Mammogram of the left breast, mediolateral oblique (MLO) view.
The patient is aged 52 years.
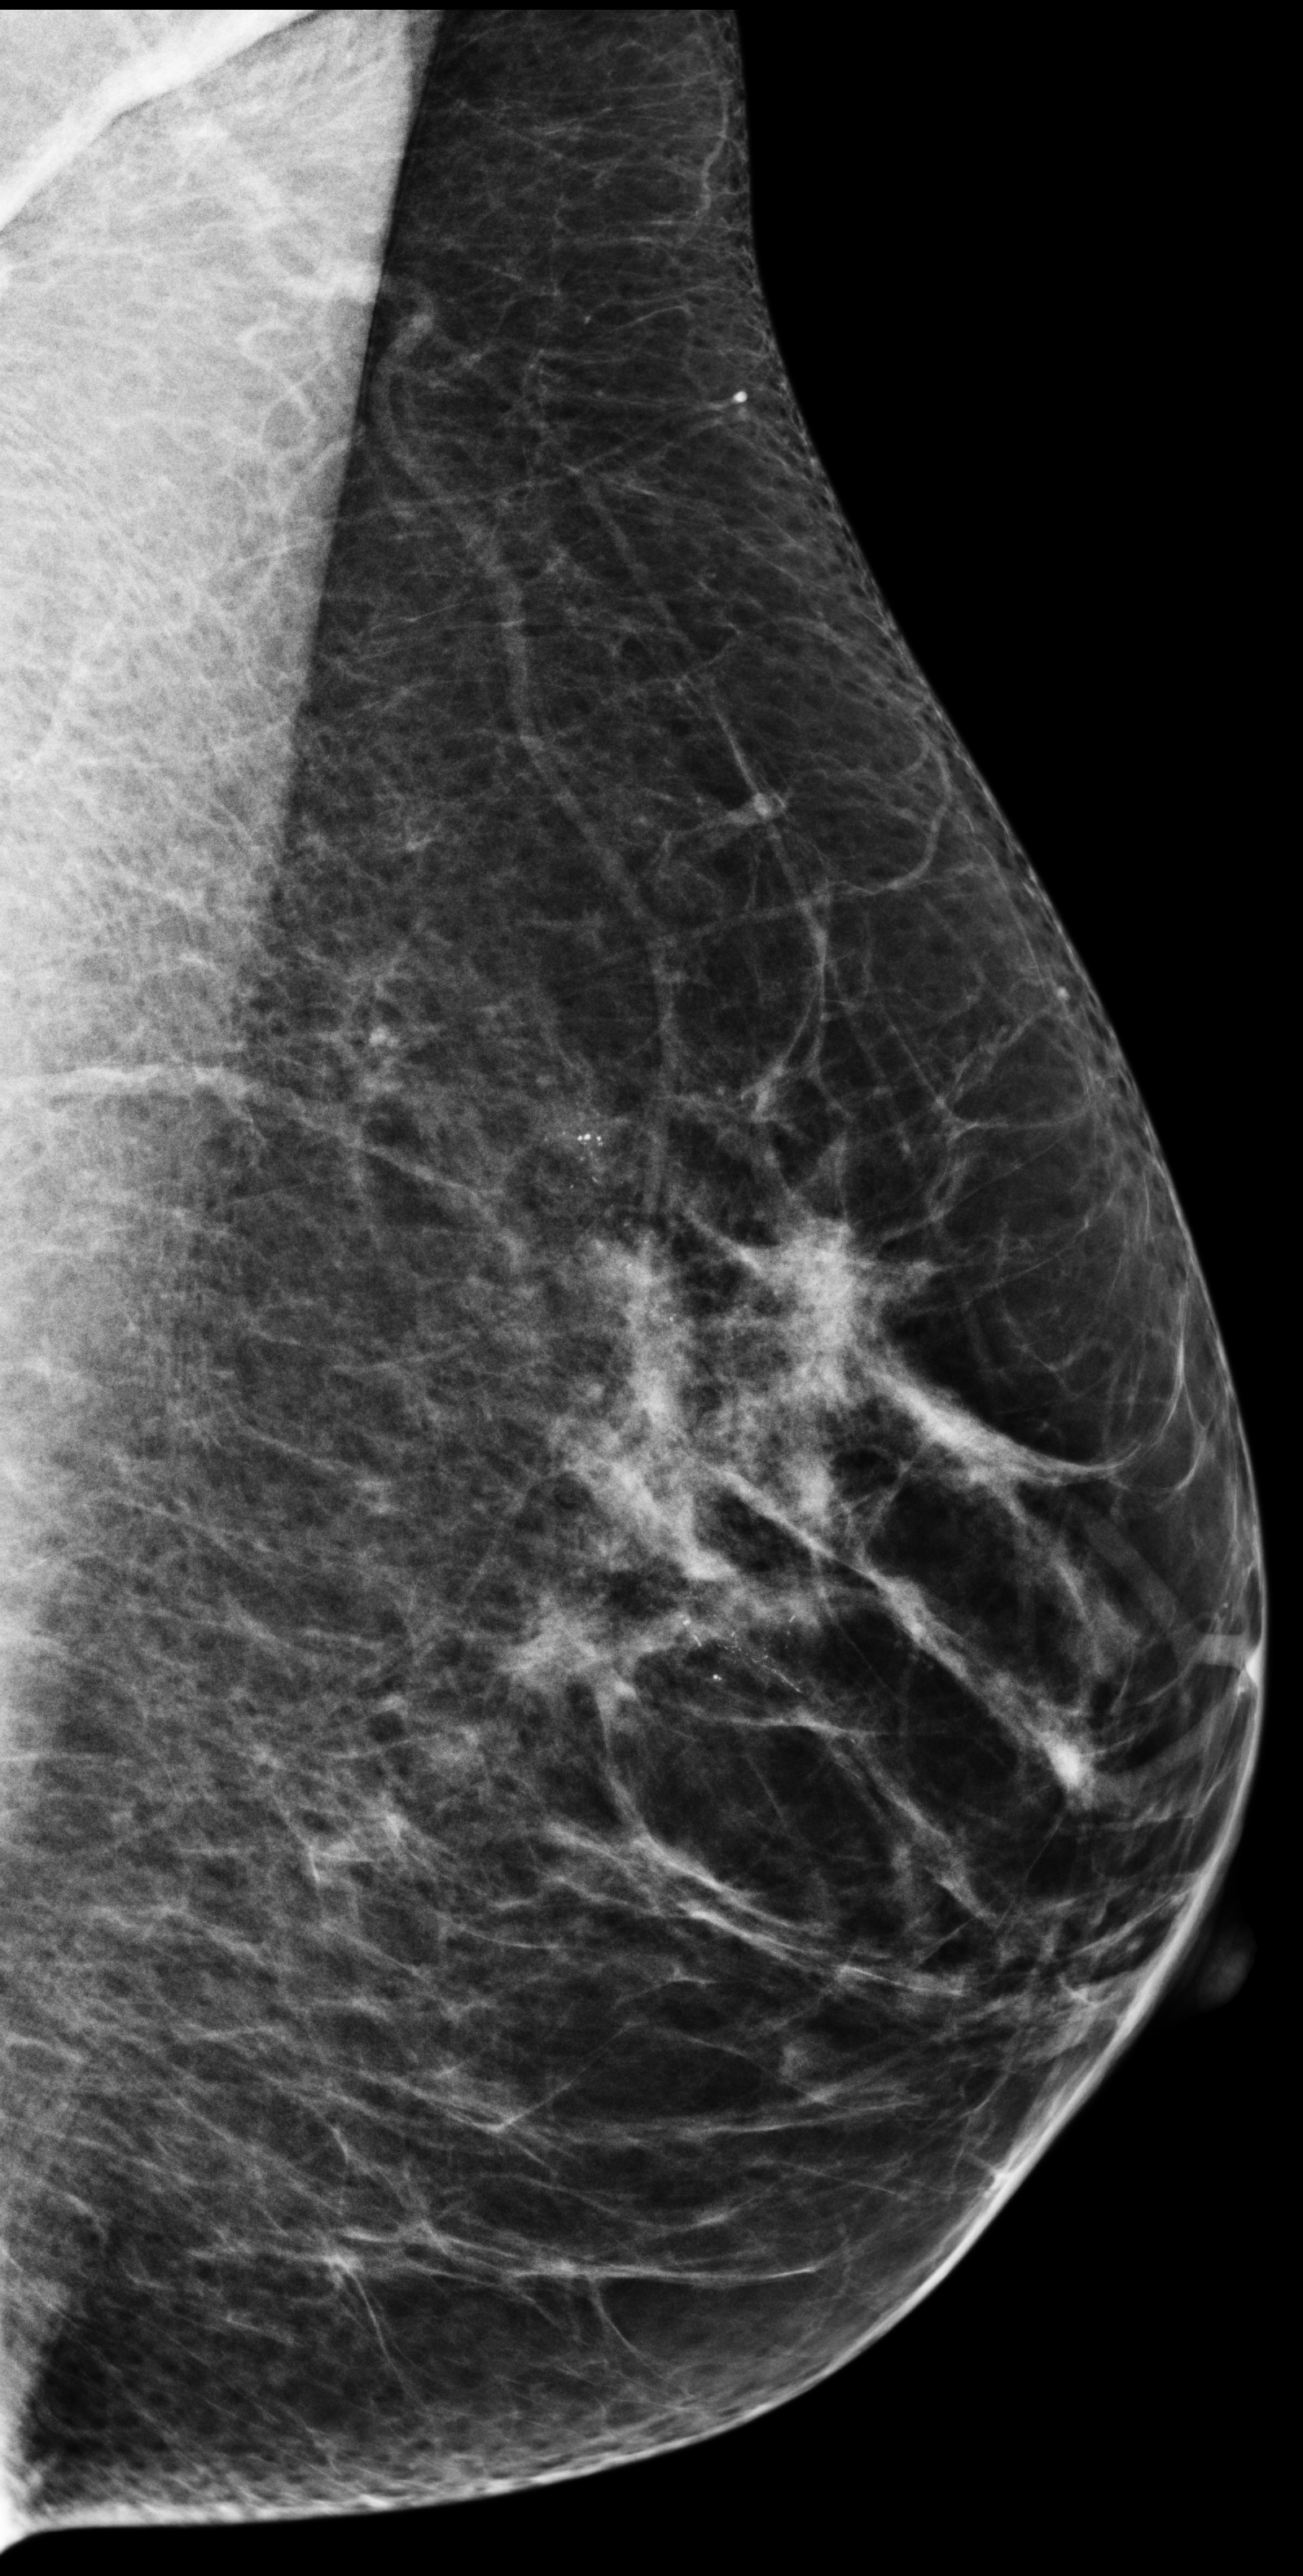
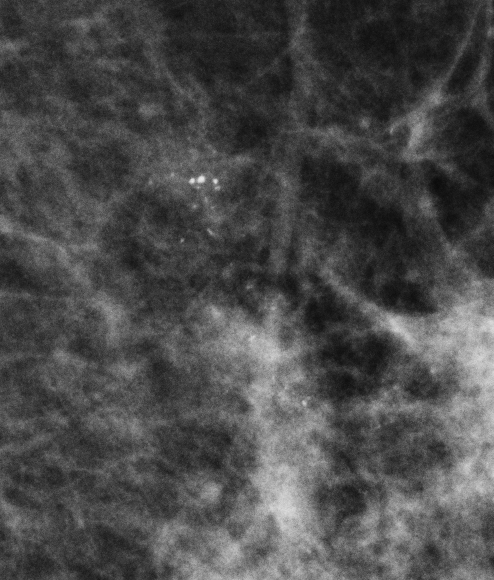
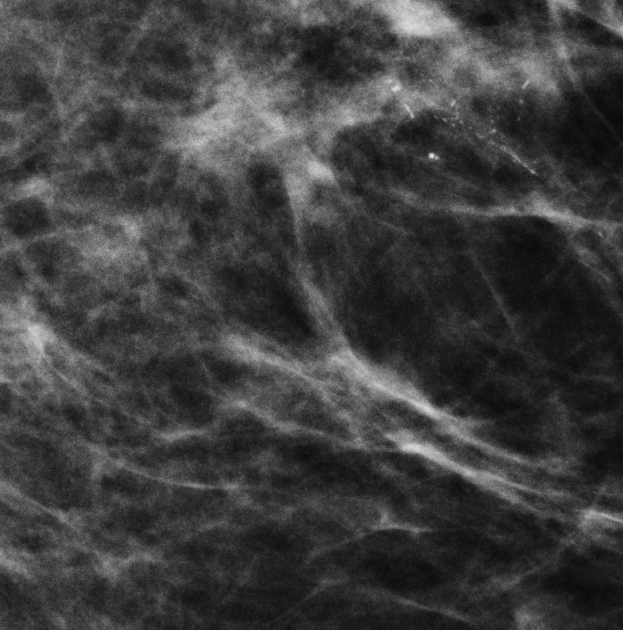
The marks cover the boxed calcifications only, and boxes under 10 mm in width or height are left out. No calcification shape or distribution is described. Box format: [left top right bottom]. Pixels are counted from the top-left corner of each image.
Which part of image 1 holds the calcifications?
Marked in image 1: calcifications, at [491 1069 709 1335] and [627 1584 842 1720].
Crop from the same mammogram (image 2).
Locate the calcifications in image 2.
Calcifications are marked in image 2 (one box): [83 96 351 423].
Image 2 contains the first of the boxes listed for image 1.
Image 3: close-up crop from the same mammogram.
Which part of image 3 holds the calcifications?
Within this crop (image 3) the box around the marked calcifications lies at [323 42 587 209].
Image 3 contains the second of the boxes listed for image 1.